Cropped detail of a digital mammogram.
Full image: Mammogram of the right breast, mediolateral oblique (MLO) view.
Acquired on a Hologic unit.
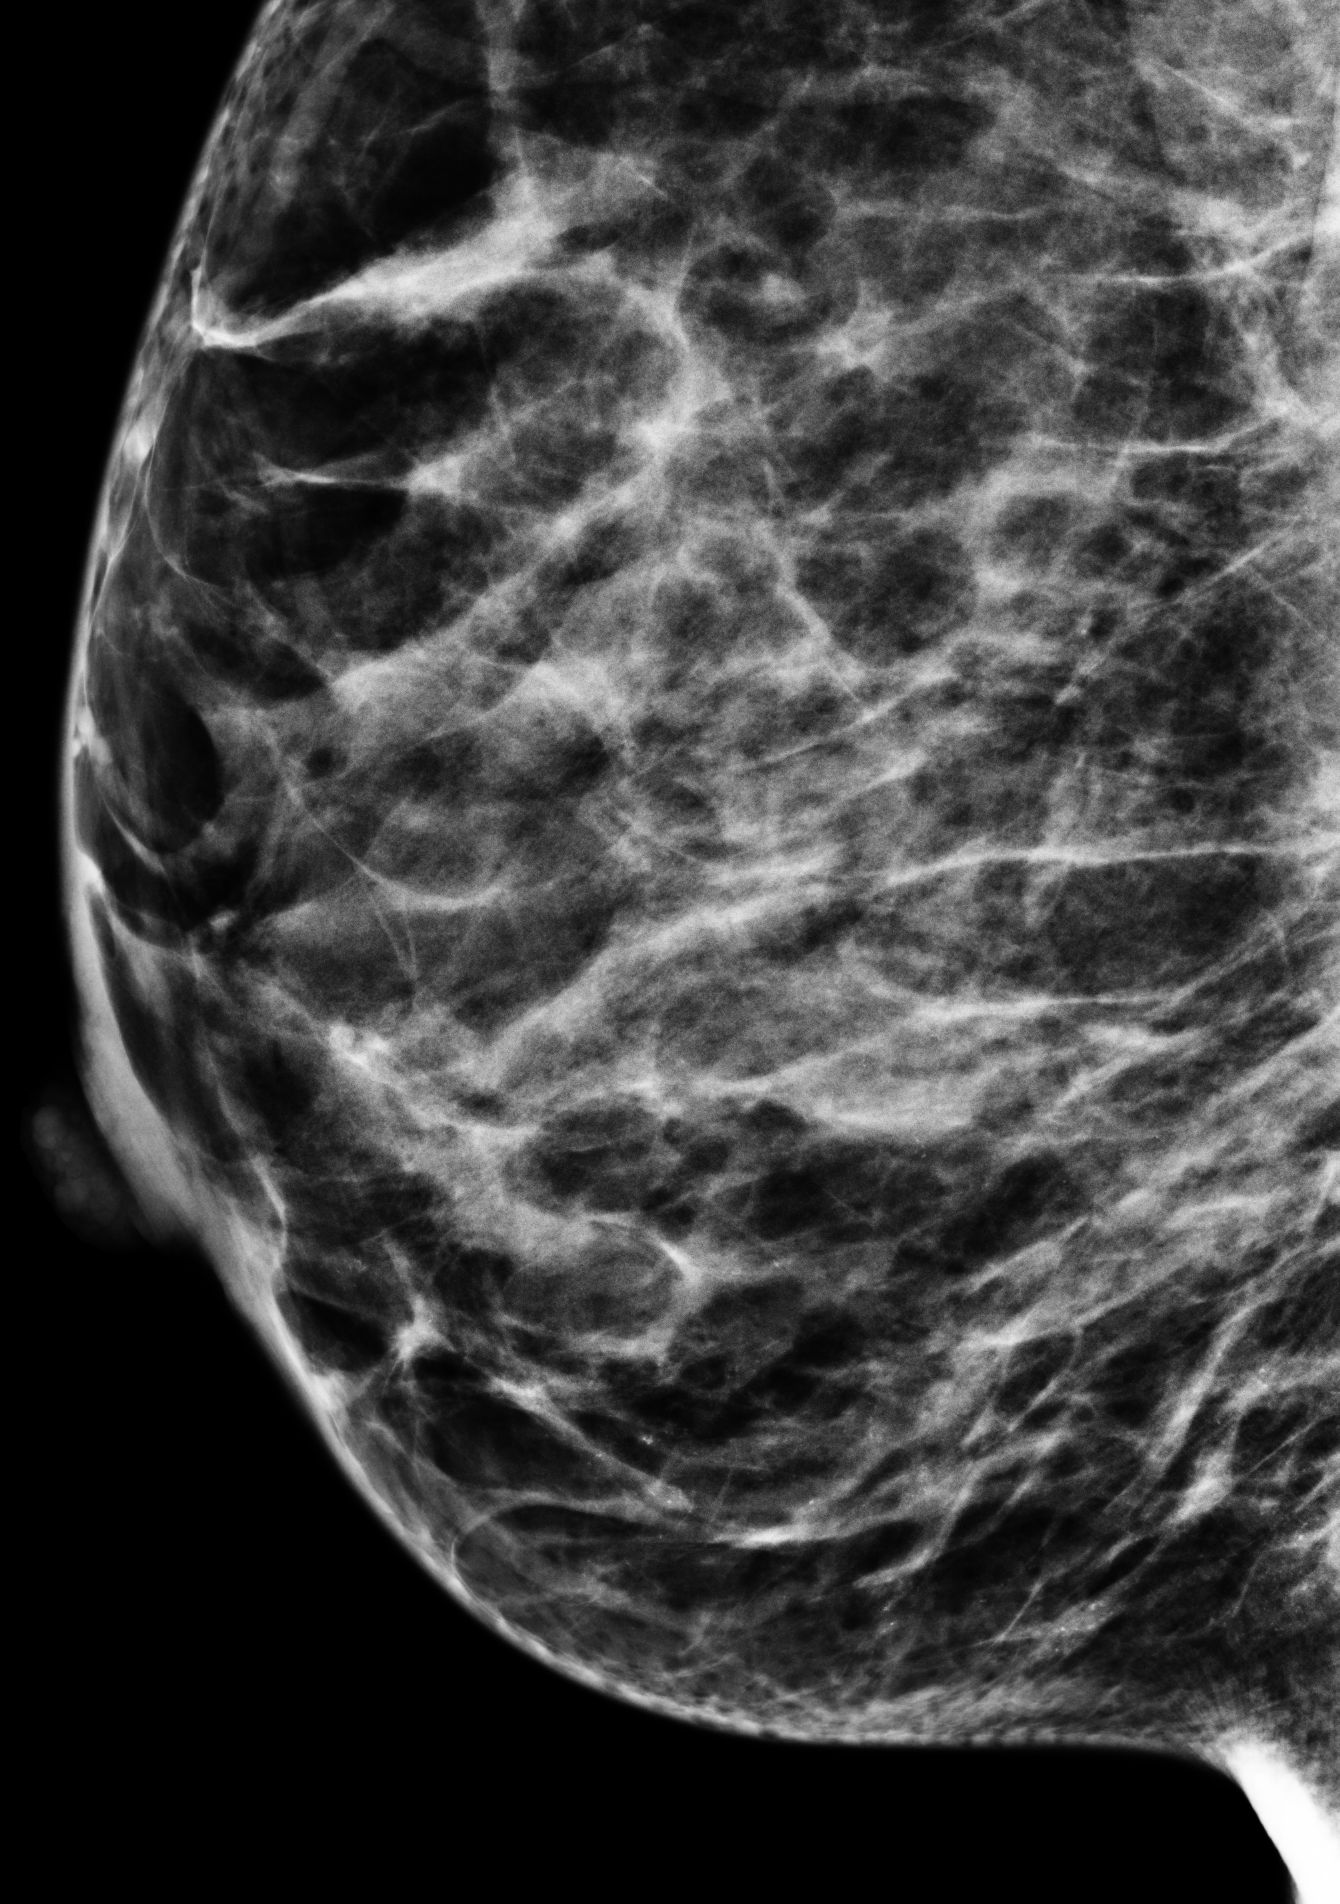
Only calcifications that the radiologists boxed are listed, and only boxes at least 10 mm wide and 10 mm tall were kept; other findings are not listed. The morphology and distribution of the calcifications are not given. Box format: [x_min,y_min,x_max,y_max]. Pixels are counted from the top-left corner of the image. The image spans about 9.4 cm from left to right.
Marked: microcalcifications, at [303,1187,1325,1627].
Size of the box: about 72 x 31 mm (width x height).